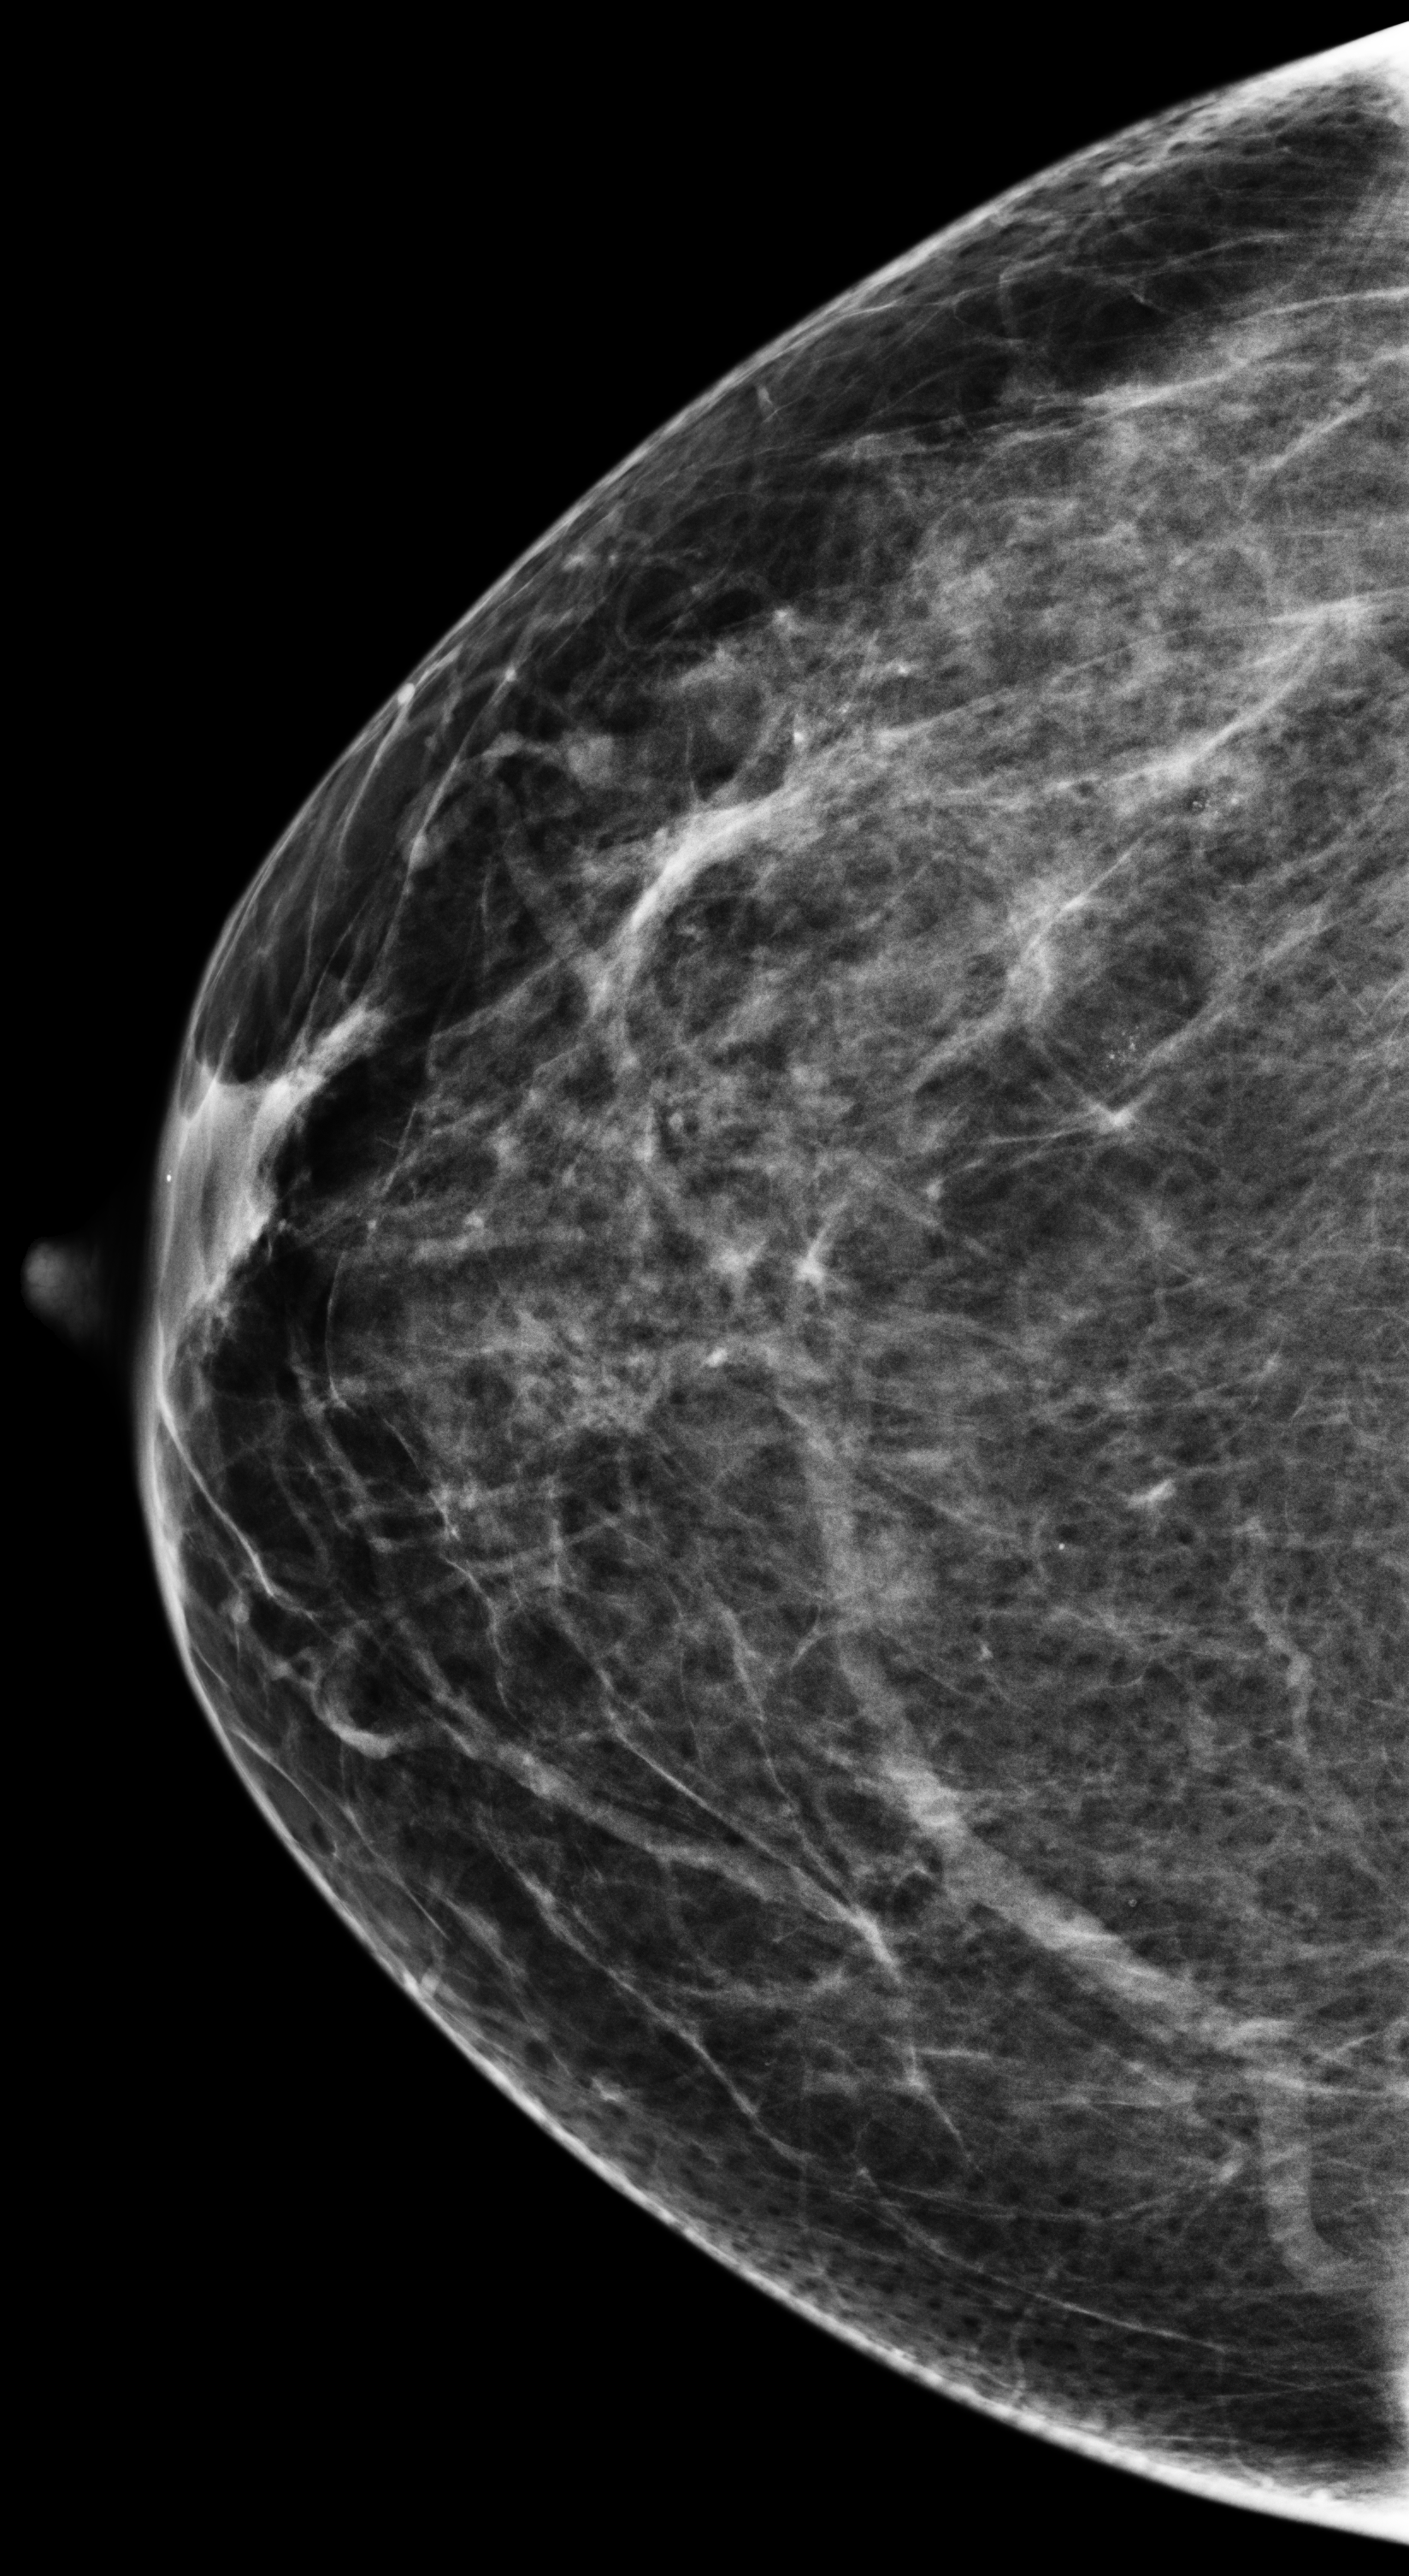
Craniocaudal (CC) view, right breast, digital mammogram.
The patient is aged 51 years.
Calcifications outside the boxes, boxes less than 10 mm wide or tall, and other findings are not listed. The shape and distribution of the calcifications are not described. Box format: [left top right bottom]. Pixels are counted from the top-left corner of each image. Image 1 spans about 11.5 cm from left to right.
Marked calcifications in image 1: [716 624 924 831]; [1088 752 1284 936]
Box sizes (width x height): about 17 x 17 mm; 16 x 15 mm
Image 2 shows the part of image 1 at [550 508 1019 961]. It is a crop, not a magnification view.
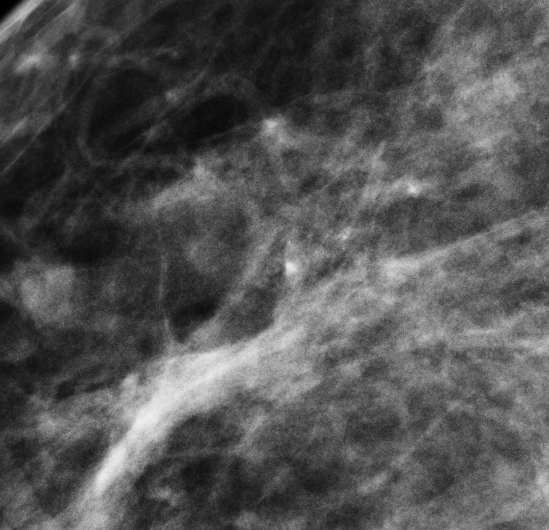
Marked calcifications in image 2: [195 136 438 378]
Image 2 contains the first of the boxes listed for image 1.
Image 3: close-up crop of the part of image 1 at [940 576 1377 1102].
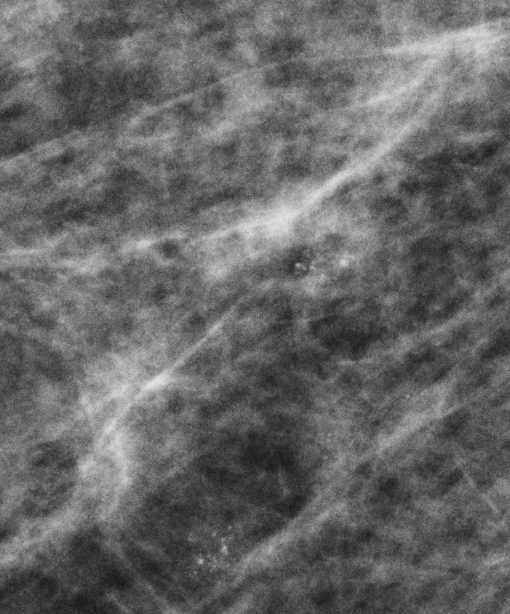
Marked calcifications in image 3: [173 205 402 421]
Image 3 contains the second of the boxes listed for image 1.